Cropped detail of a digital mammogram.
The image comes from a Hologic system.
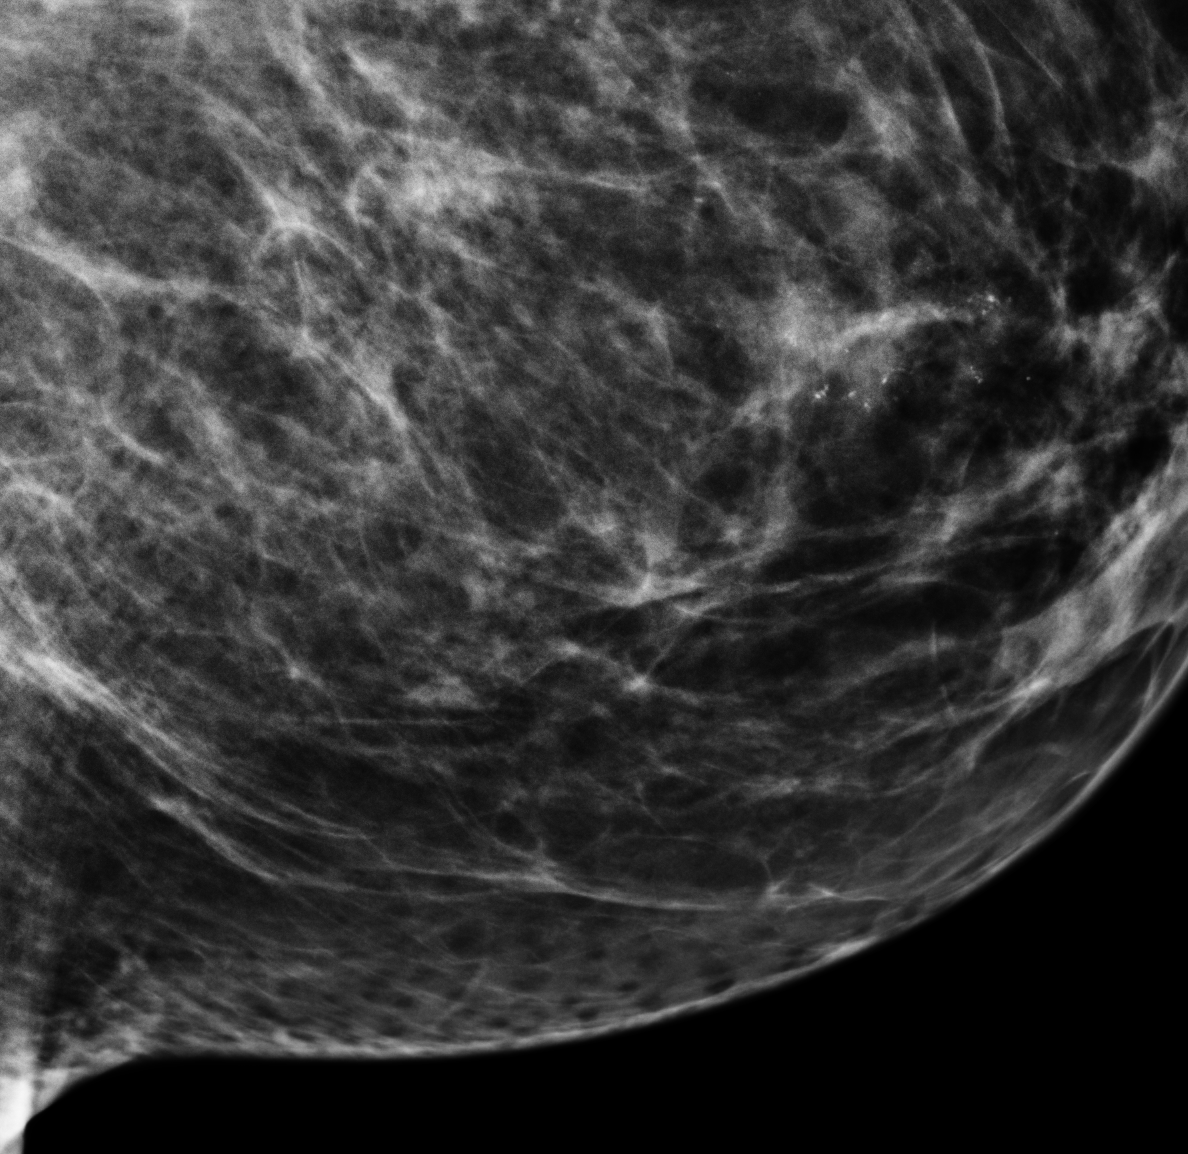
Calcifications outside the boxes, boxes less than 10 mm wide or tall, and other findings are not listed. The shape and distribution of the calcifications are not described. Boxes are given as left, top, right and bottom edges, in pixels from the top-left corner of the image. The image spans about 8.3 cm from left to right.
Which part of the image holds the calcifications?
Marked: calcifications, at {"left": 690, "top": 165, "right": 1098, "bottom": 573}.
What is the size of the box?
The box measures about 29 x 29 mm (width x height).